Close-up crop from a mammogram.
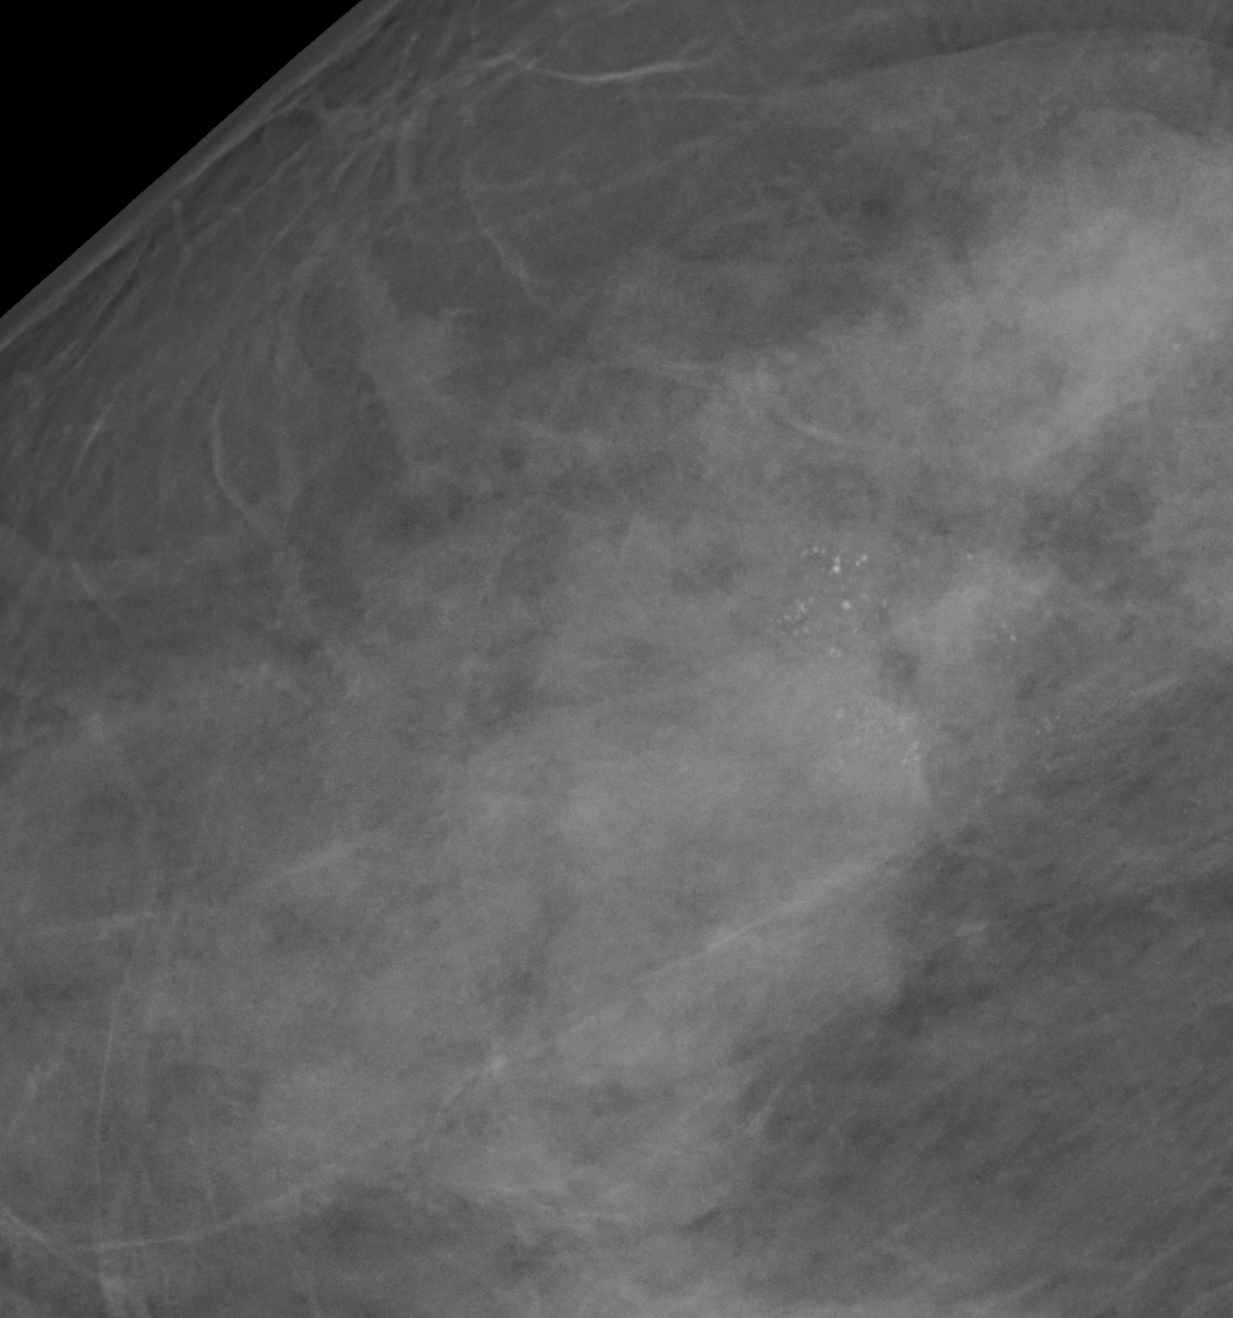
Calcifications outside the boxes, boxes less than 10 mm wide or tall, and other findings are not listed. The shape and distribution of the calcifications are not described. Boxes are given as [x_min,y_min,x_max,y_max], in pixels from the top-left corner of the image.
{"finding": "calcifications", "boxes": [[687,489,1099,851]]}